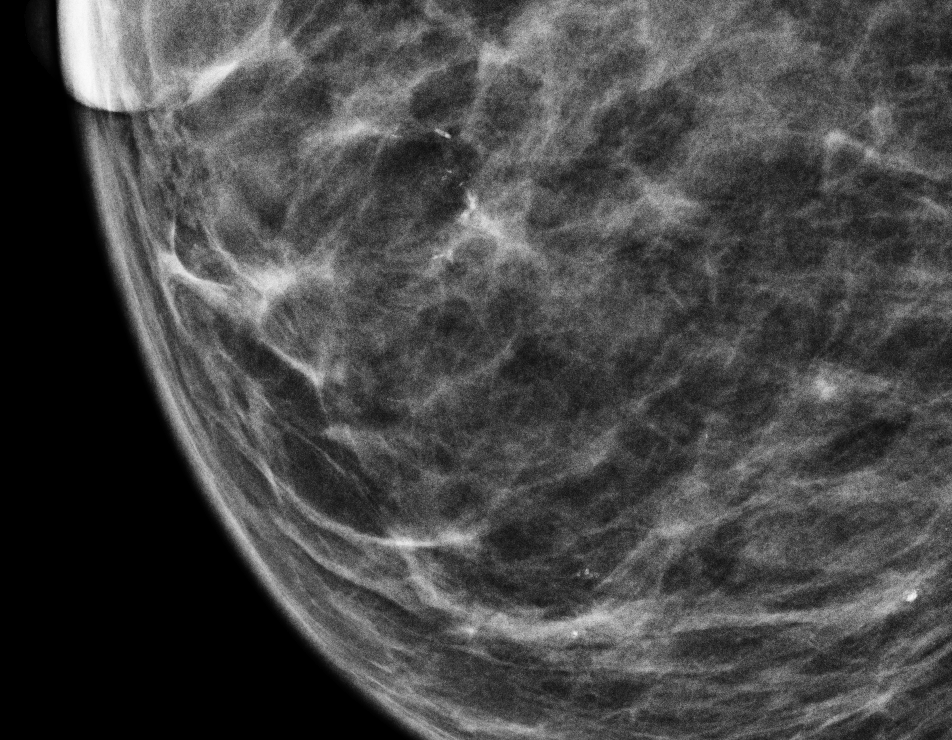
Part of a mammogram, cropped from the full view.
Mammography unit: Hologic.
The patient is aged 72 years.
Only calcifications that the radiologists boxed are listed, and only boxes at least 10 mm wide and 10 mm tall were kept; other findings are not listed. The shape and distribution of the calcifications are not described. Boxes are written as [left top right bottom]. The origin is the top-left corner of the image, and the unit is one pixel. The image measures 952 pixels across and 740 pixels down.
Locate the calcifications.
Microcalcifications are marked (one box): [336 94 564 300].